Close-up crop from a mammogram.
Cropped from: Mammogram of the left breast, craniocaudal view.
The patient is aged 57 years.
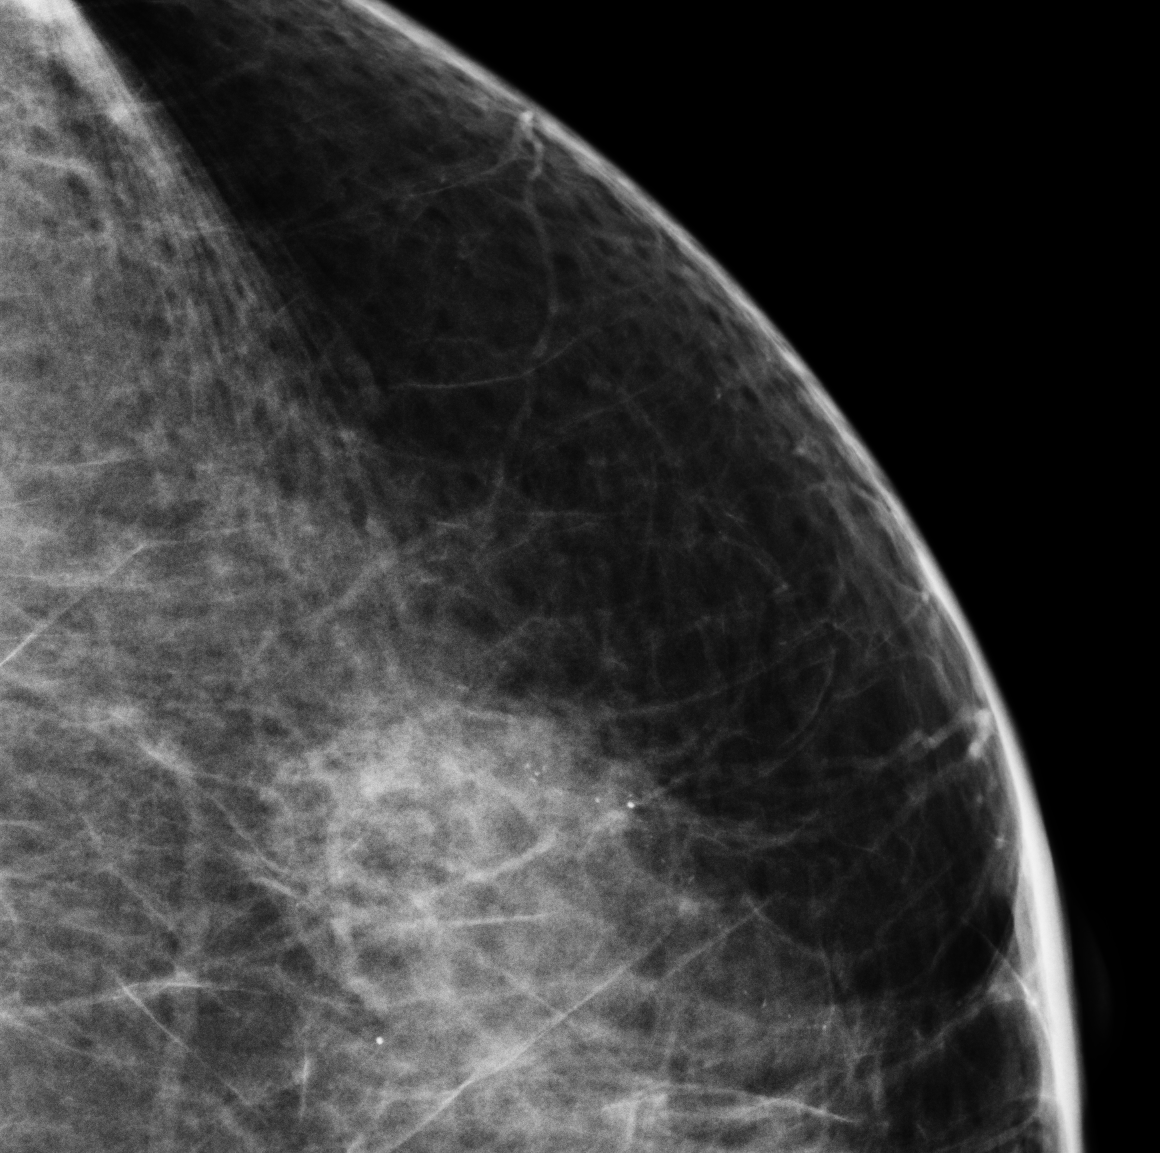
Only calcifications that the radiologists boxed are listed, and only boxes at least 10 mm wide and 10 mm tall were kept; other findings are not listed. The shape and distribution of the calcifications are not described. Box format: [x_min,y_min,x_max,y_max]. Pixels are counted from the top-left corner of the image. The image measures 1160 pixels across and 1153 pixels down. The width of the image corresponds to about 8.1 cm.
Calcifications are marked (one box): [492,710,875,1052].
Size of the box: about 27 x 24 mm (width x height).